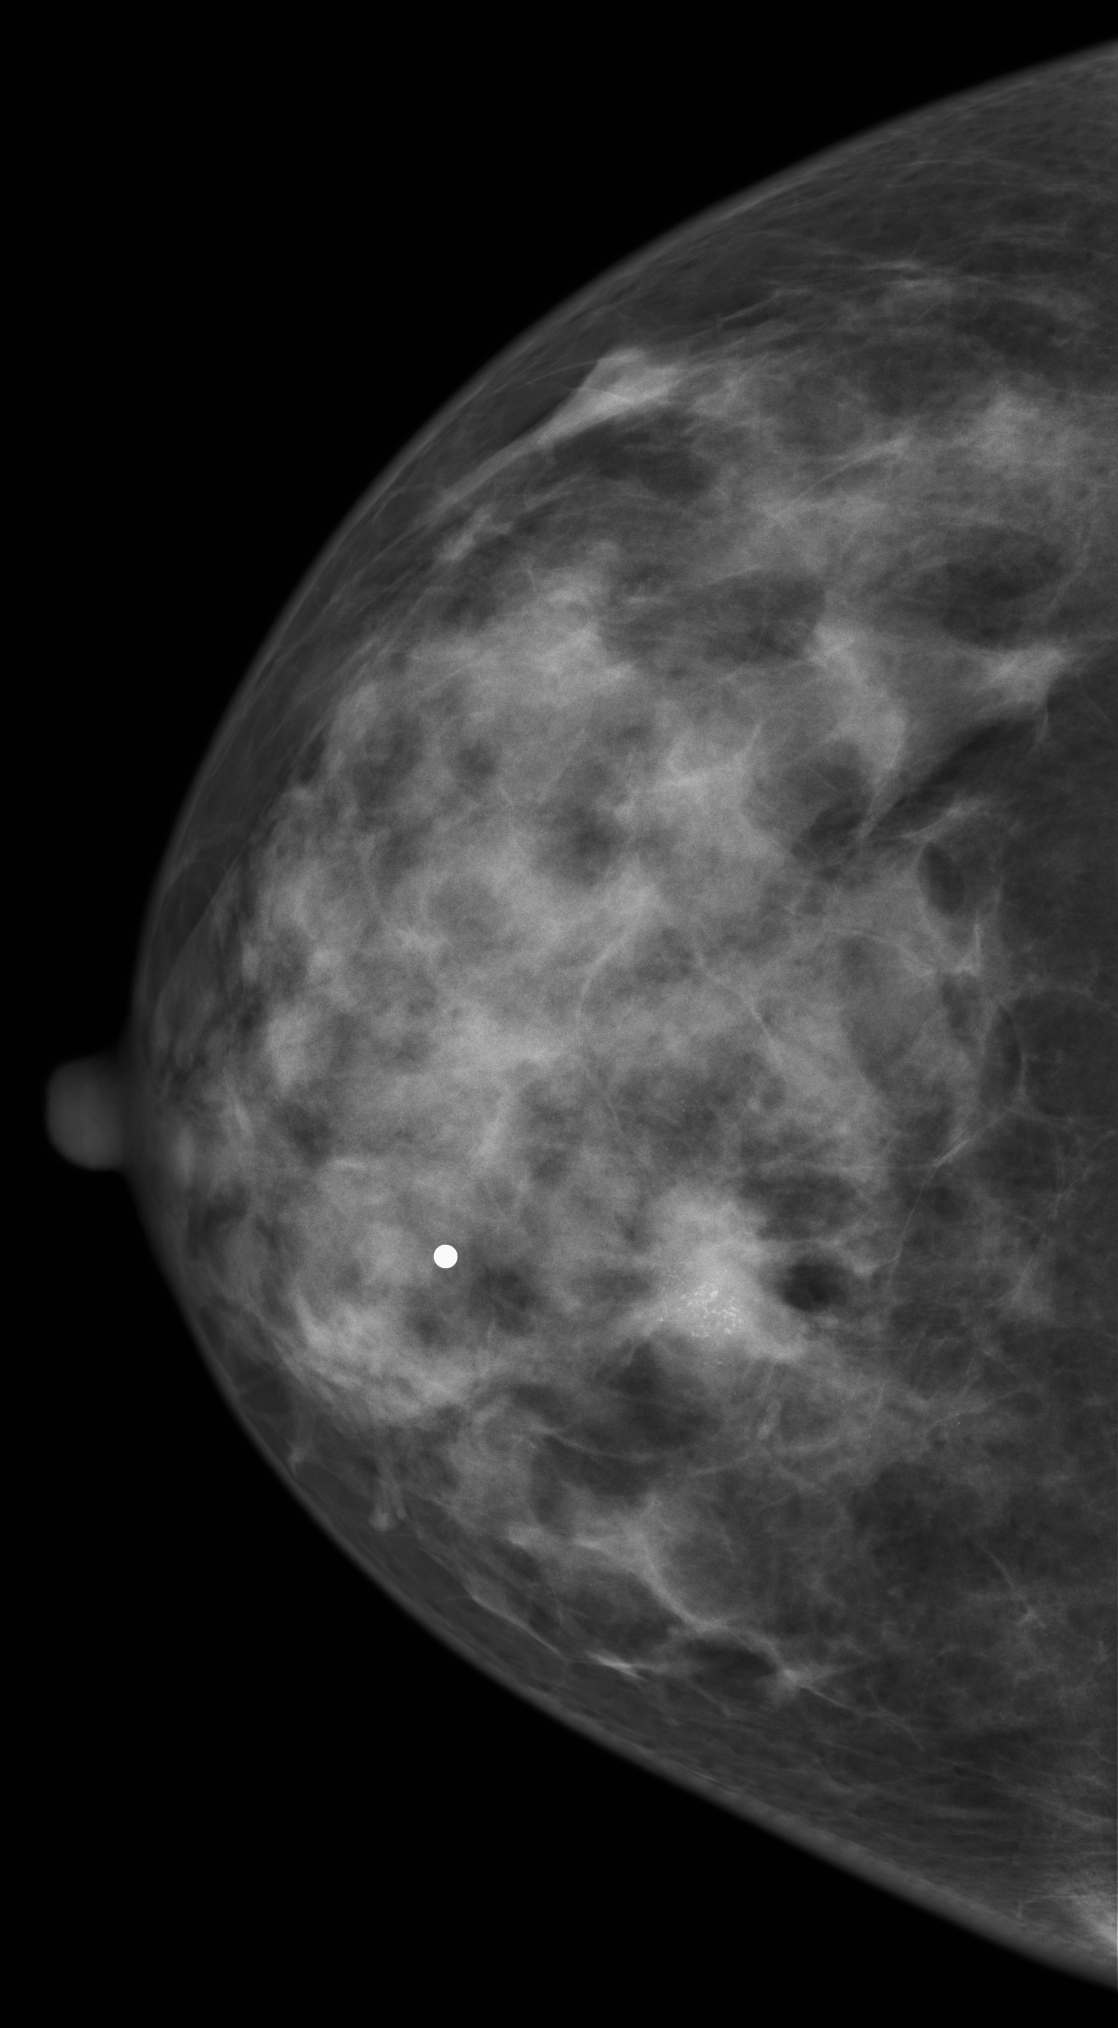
Right craniocaudal mammogram.
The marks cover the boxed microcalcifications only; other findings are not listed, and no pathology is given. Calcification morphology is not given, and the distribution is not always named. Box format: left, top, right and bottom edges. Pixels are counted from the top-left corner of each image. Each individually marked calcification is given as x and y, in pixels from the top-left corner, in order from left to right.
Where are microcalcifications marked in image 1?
In image 1, one box marks a microcalcification cluster, at {"left": 624, "top": 1239, "right": 774, "bottom": 1380}.
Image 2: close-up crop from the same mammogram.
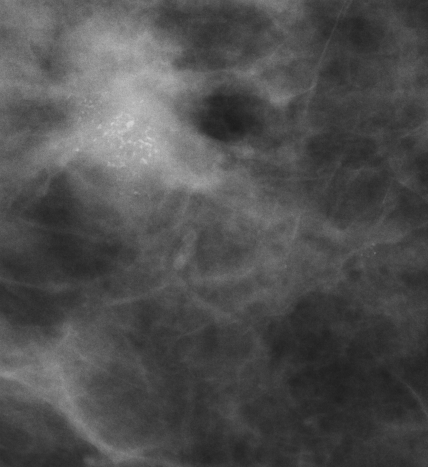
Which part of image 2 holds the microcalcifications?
In image 2, the box around the marked calcifications lies at {"left": 40, "top": 69, "right": 190, "bottom": 210}.
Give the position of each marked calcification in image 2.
The radiologists marked 27 calcifications individually in image 2, at {"x": 77, "y": 149}, {"x": 79, "y": 118}, {"x": 82, "y": 112}, {"x": 85, "y": 100}, {"x": 90, "y": 101}, {"x": 91, "y": 106}, {"x": 94, "y": 140}, {"x": 99, "y": 126}, {"x": 105, "y": 133}, {"x": 109, "y": 164}, {"x": 112, "y": 123}, {"x": 113, "y": 165}, {"x": 120, "y": 147}, {"x": 123, "y": 164}, {"x": 130, "y": 141}, {"x": 131, "y": 122}, {"x": 133, "y": 154}, {"x": 134, "y": 143}, {"x": 135, "y": 192}, {"x": 141, "y": 101}, {"x": 141, "y": 141}, {"x": 144, "y": 160}, {"x": 148, "y": 129}, {"x": 148, "y": 144}, {"x": 149, "y": 138}, {"x": 149, "y": 154}, {"x": 156, "y": 151}.